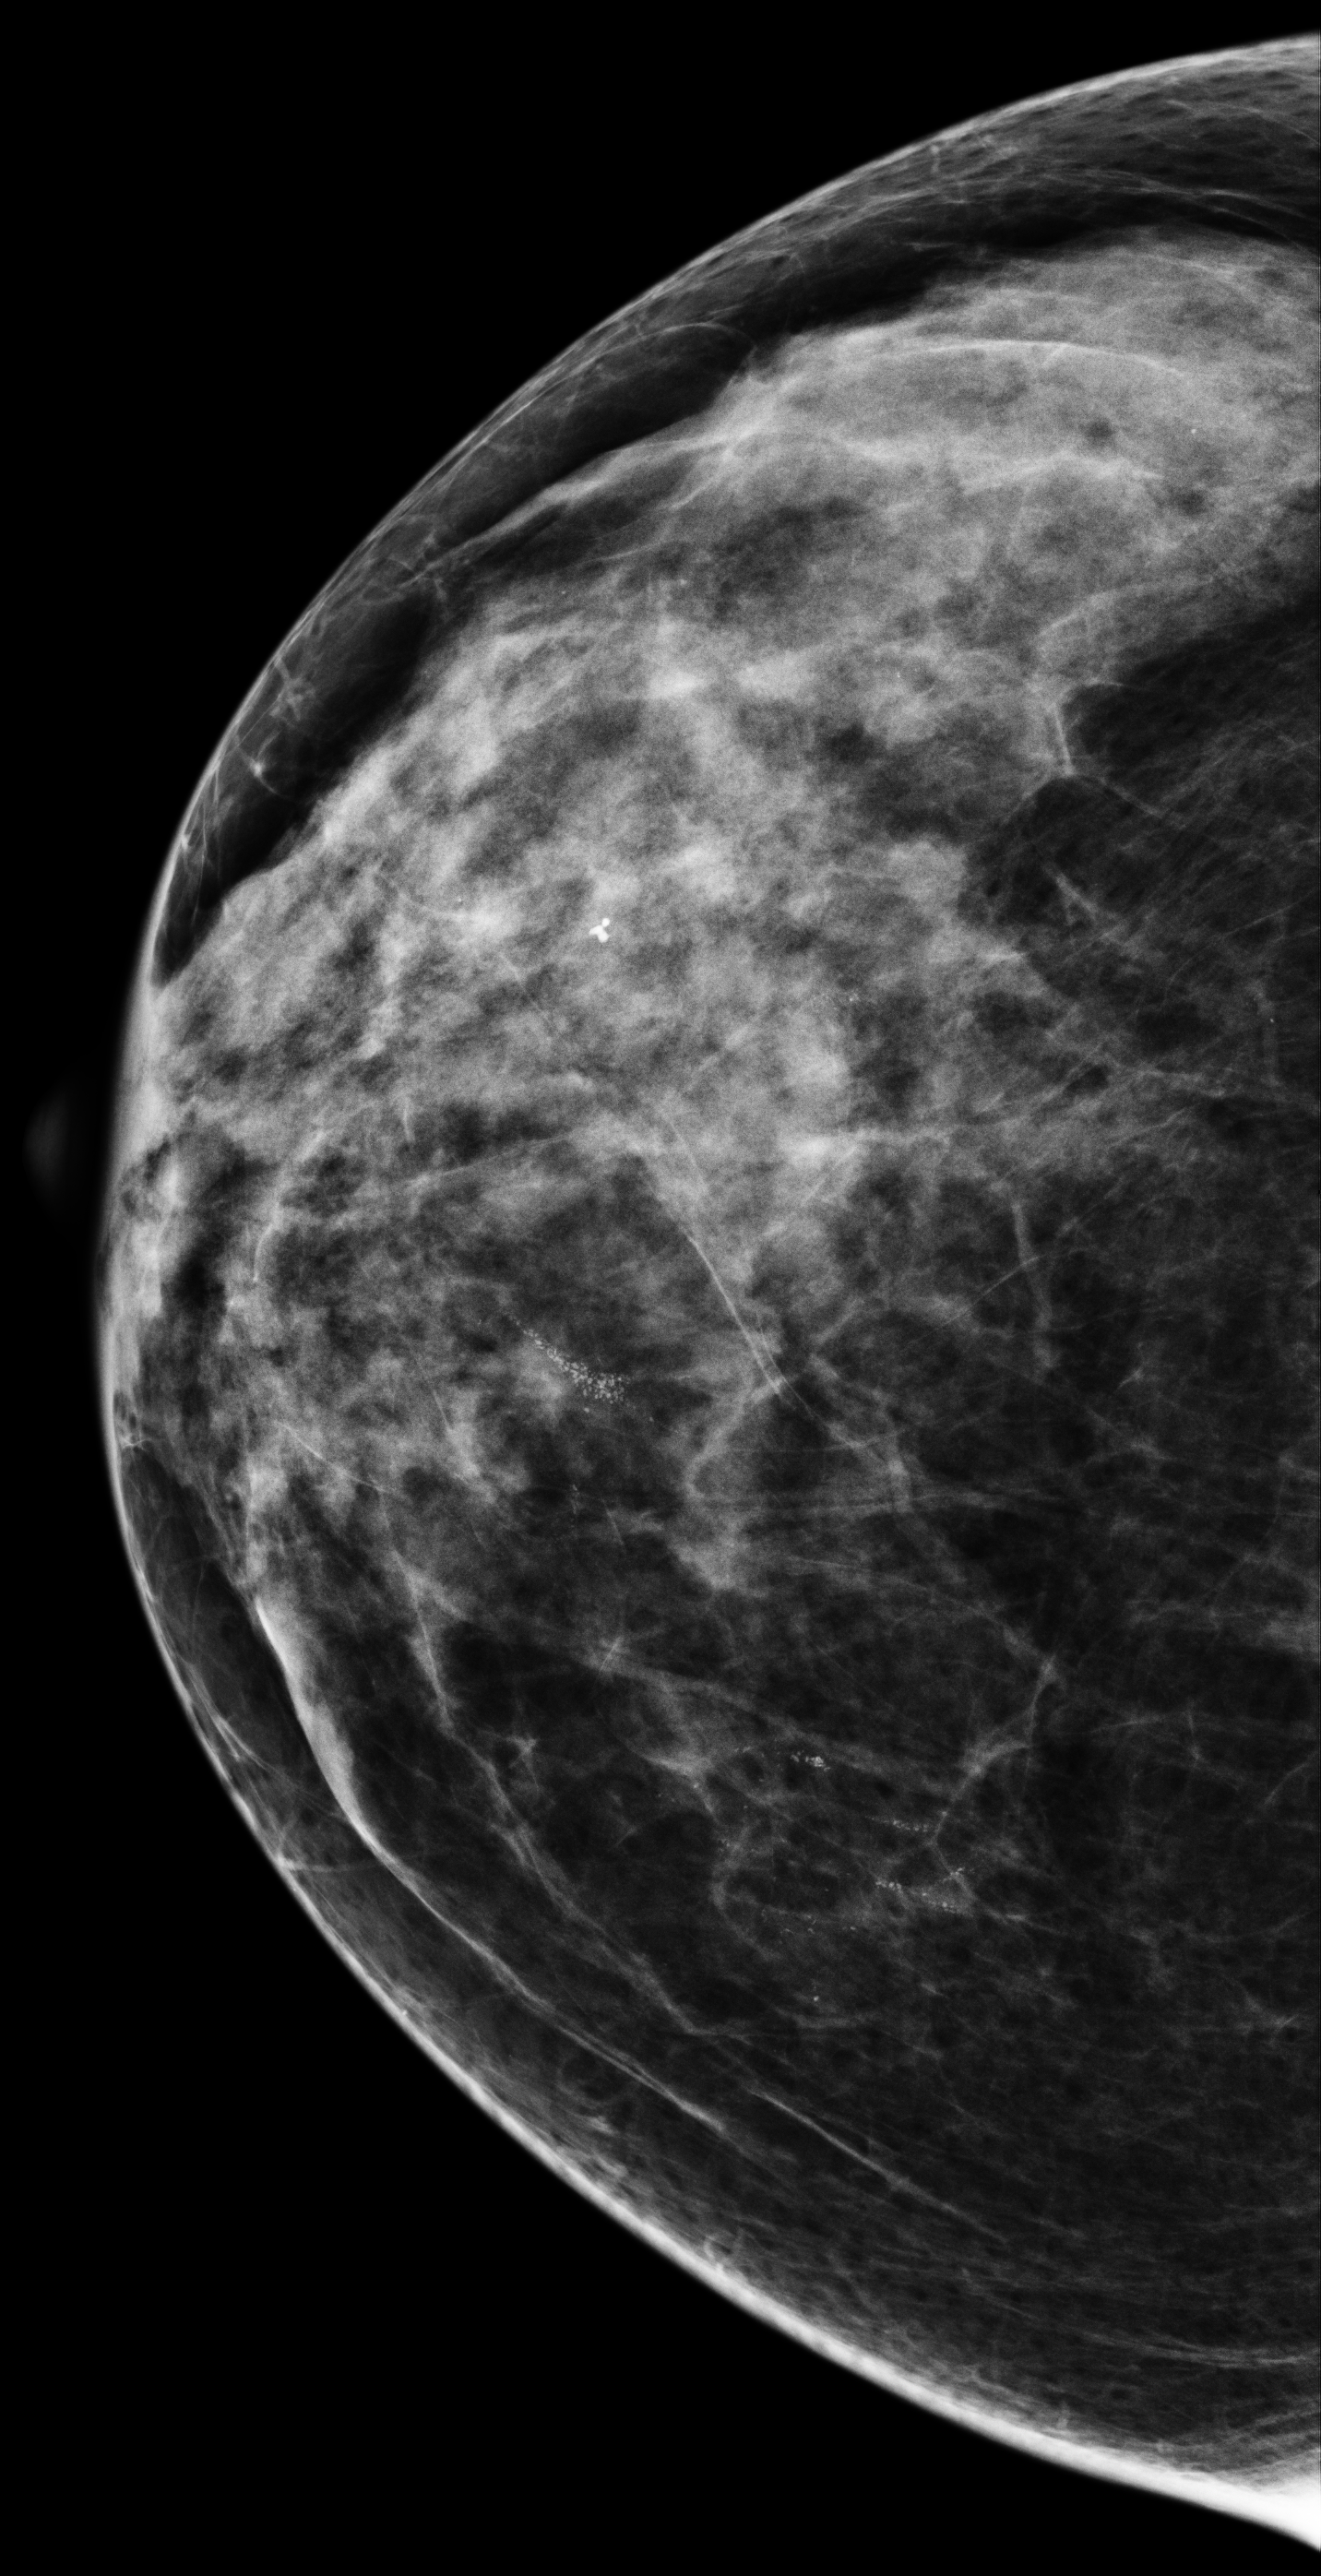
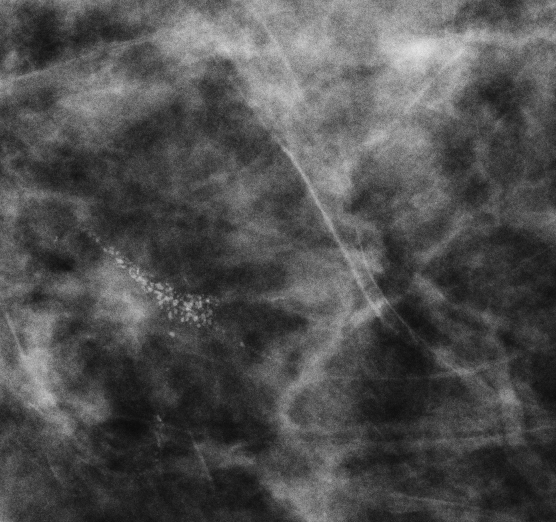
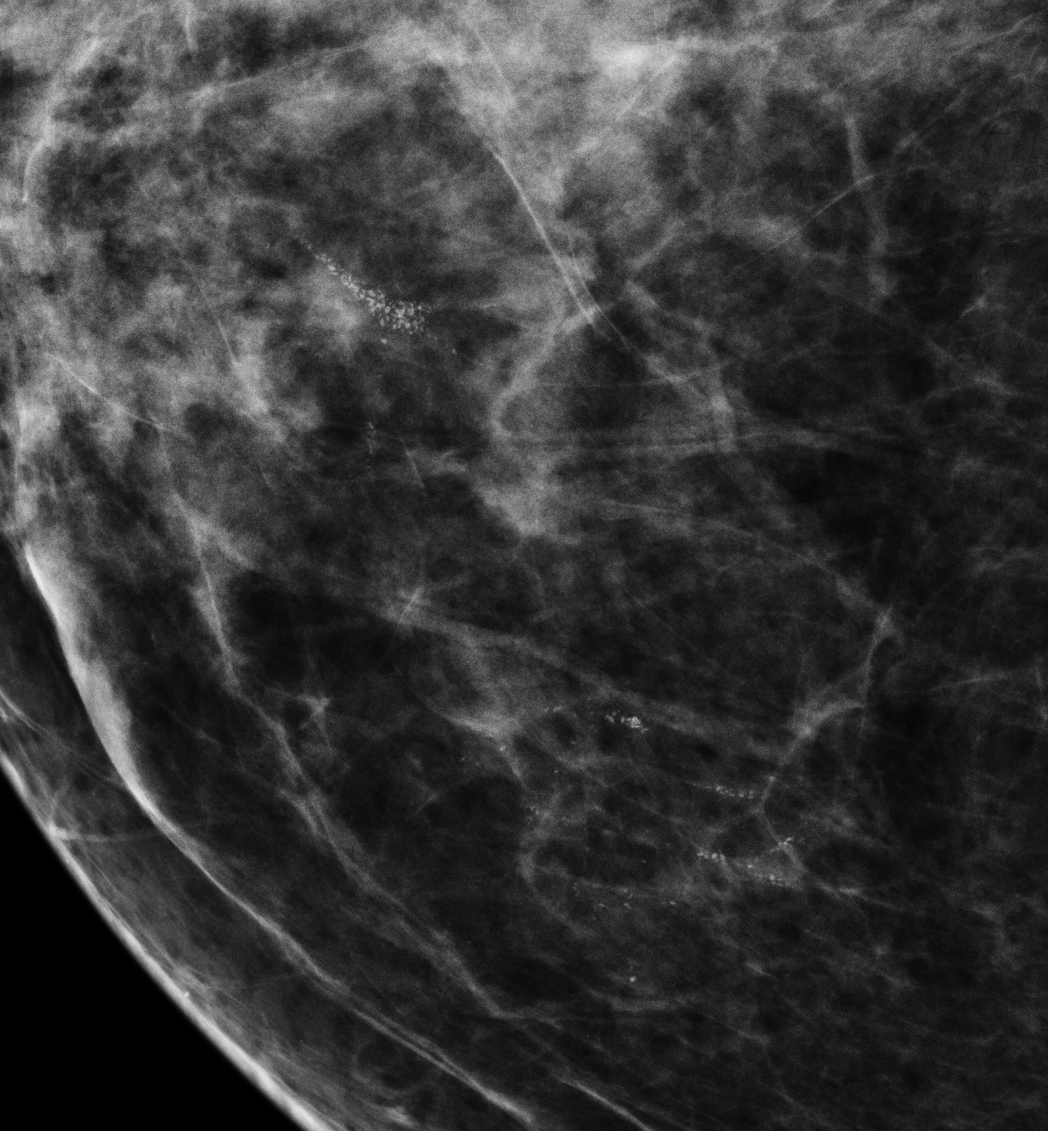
Examination: mammography. Right breast, CC view.
The image comes from a Hologic system.
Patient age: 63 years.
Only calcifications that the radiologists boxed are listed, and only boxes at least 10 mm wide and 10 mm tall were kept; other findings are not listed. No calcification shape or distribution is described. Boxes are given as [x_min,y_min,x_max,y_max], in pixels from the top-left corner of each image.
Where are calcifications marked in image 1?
Marked in image 1: microcalcifications, at [458,1290,672,1450] and [672,1700,1050,2023].
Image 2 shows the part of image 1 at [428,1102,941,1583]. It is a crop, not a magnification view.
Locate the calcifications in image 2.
In image 2, one box marks microcalcifications, at [33,204,265,378].
Image 2 contains the first of the boxes listed for image 1.
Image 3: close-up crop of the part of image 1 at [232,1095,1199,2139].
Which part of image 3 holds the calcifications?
The marked calcifications lie within [245,211,477,385] and [477,656,886,1006] in image 3.